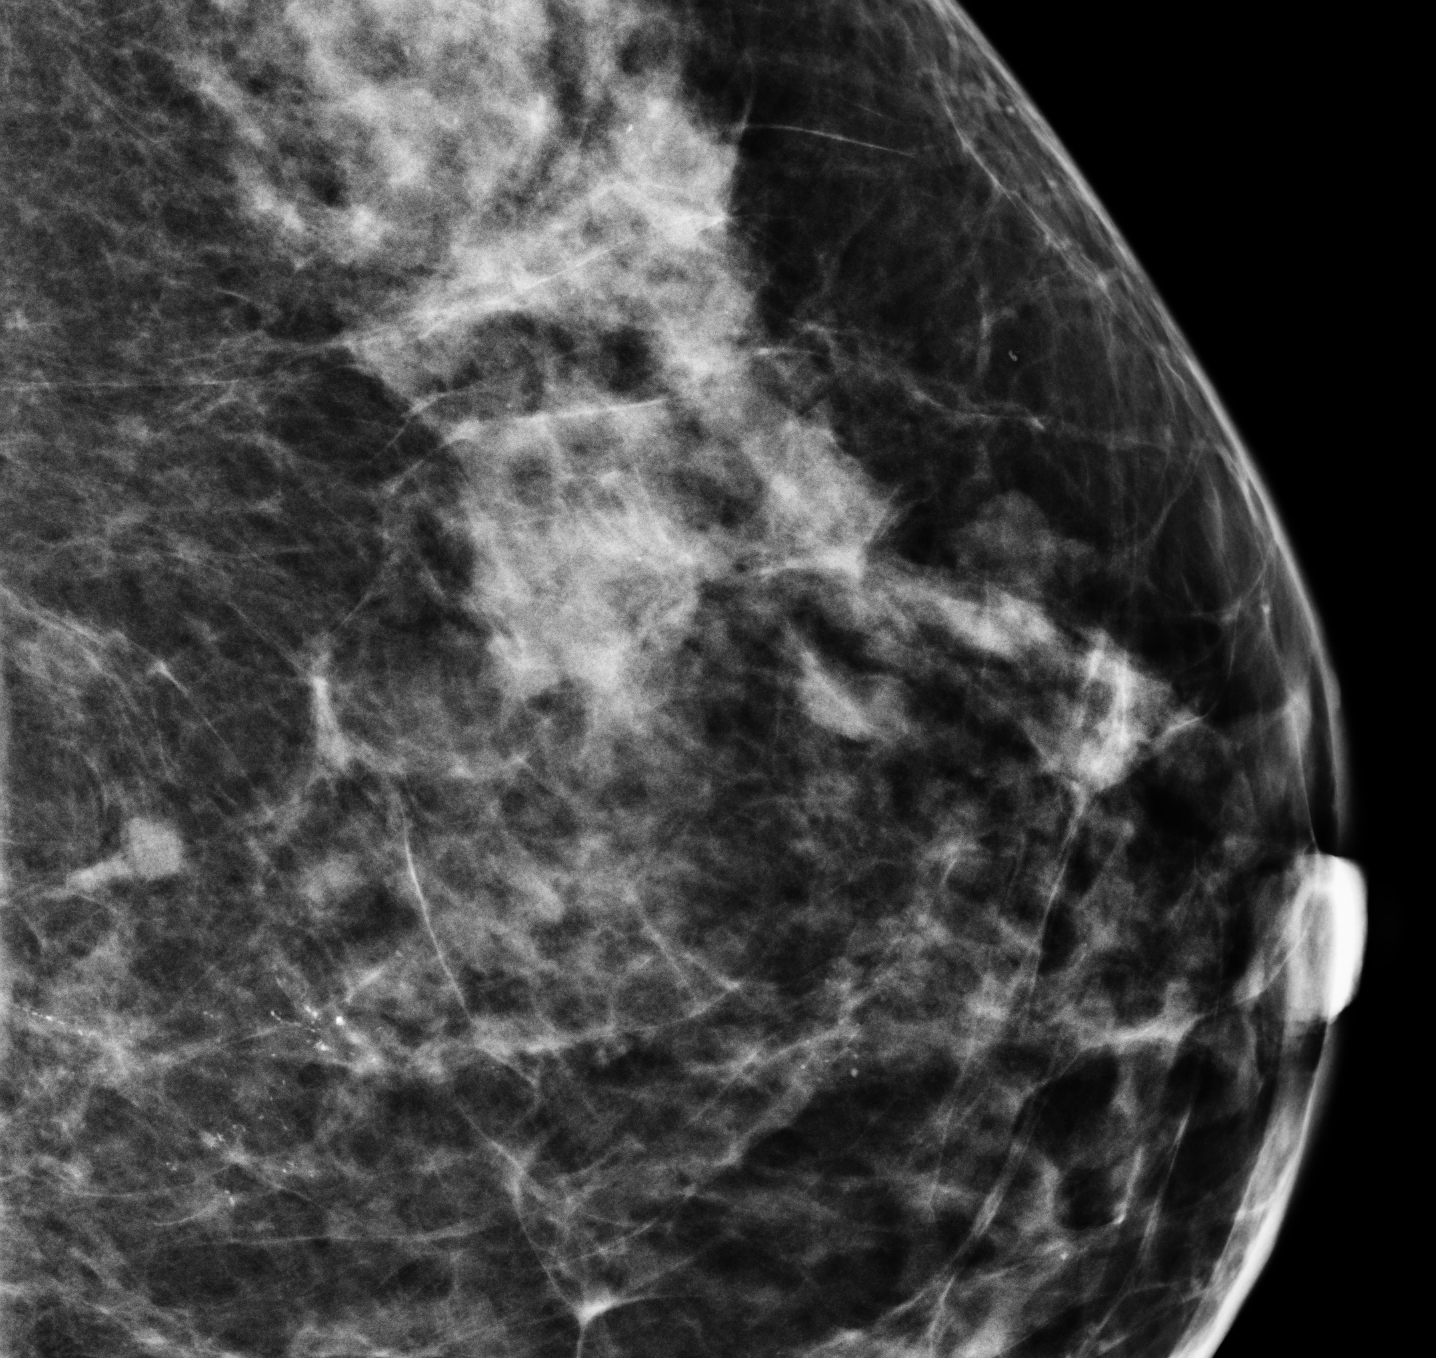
This image is cropped from a mammogram.
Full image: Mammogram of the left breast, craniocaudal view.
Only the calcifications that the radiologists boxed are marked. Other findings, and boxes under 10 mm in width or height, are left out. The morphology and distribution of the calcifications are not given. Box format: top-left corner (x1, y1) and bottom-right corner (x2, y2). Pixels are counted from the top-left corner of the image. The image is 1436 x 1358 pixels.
In the image, one box marks microcalcifications, at (x1=5, y1=963, x2=410, y2=1210).